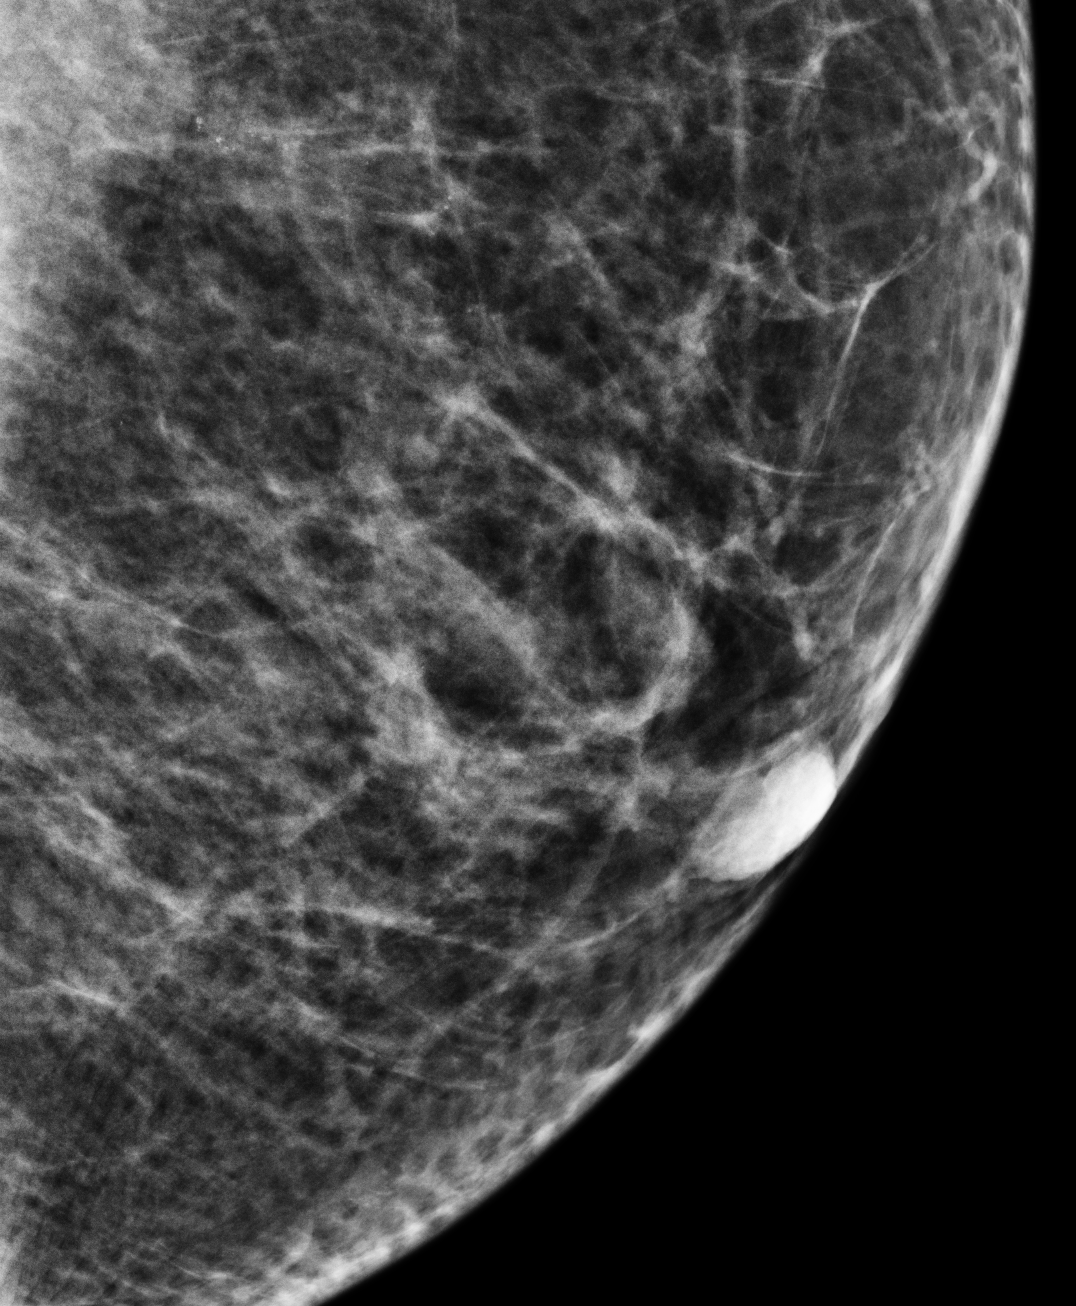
Cropped detail of a digital mammogram.
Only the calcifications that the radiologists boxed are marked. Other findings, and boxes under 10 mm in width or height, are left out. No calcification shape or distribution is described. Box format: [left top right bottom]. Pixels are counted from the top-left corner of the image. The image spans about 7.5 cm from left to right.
The radiologists marked microcalcifications: [156 81 470 229].
The box measures about 22 x 10 mm (width x height).